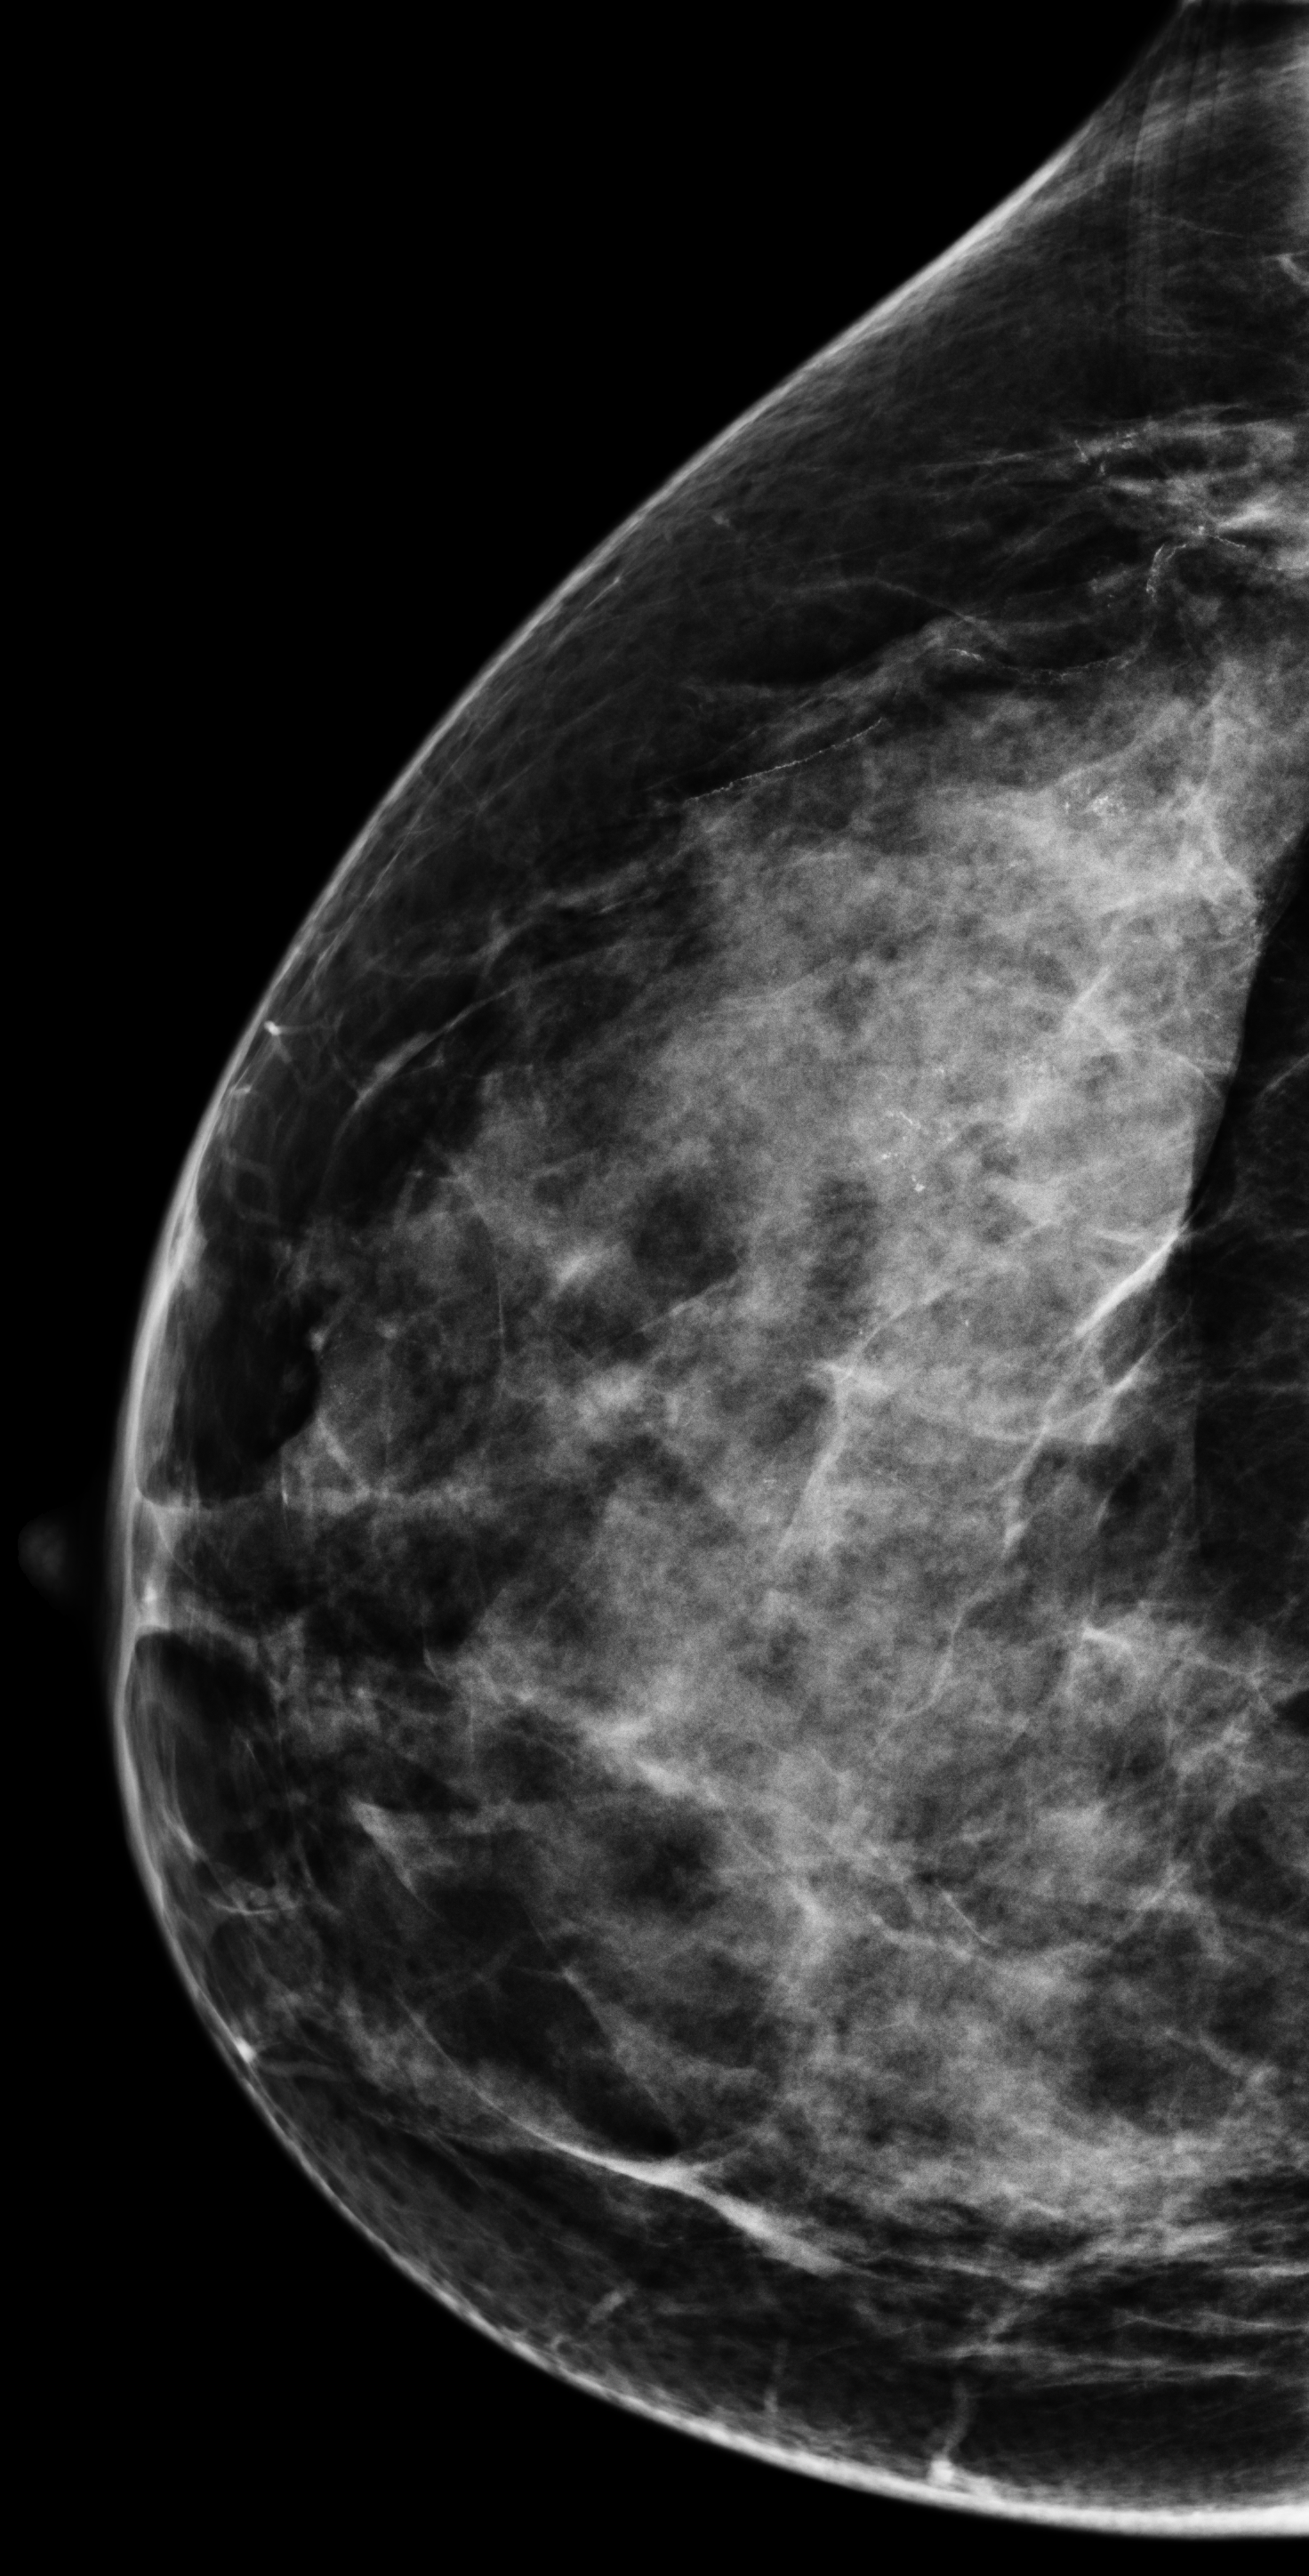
Digital mammography, right breast, craniocaudal (CC) projection.
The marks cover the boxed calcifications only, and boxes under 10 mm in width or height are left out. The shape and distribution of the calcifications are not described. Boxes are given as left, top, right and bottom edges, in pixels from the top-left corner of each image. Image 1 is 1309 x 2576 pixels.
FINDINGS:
The radiologists marked calcifications in image 1: {"left": 807, "top": 752, "right": 1264, "bottom": 1391}.
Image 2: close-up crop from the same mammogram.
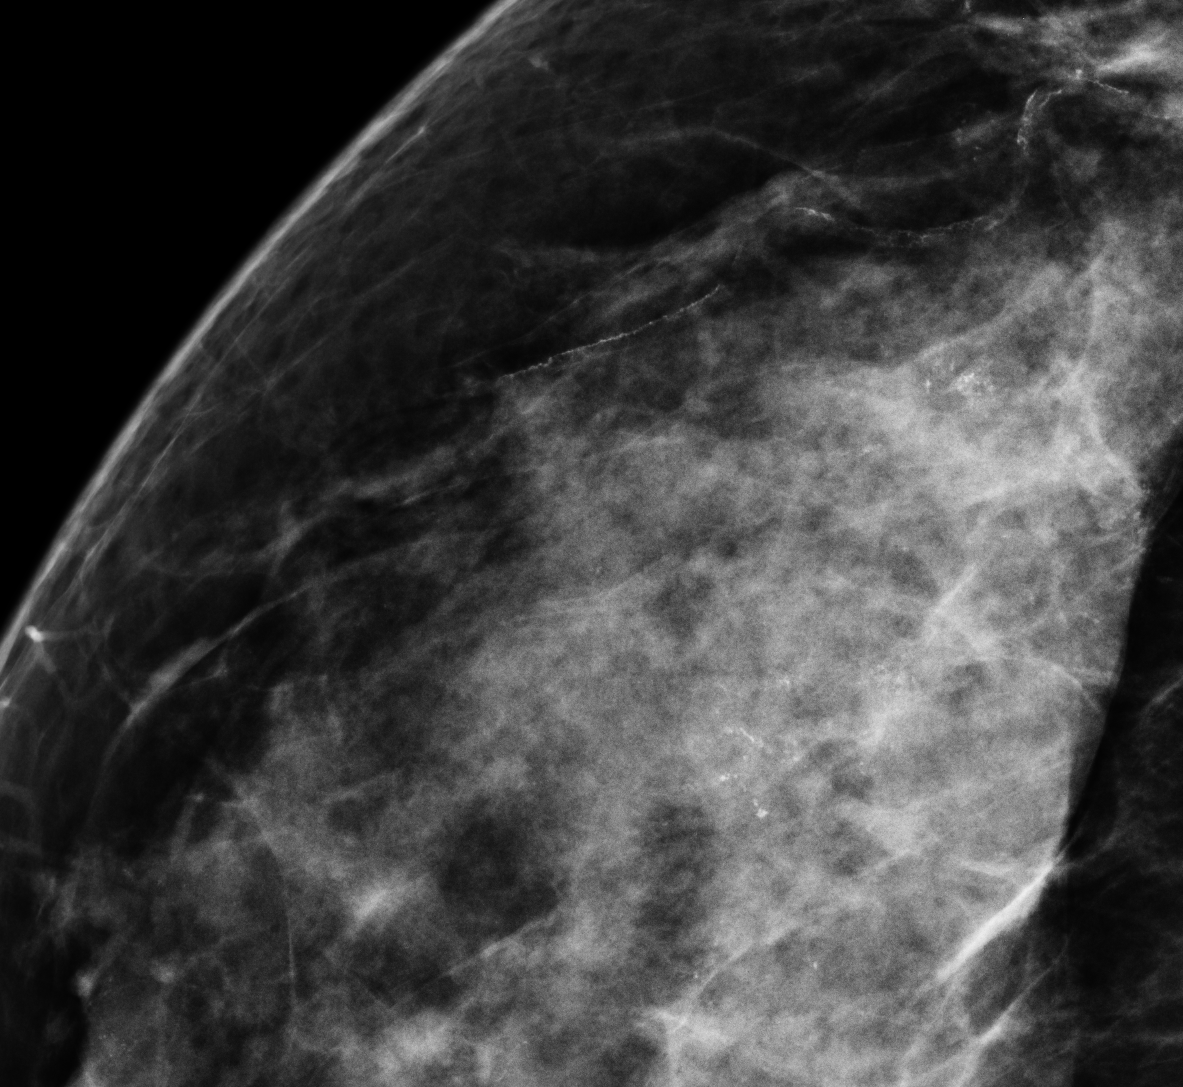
Marked in image 2: calcifications, at {"left": 636, "top": 323, "right": 1149, "bottom": 1042}.